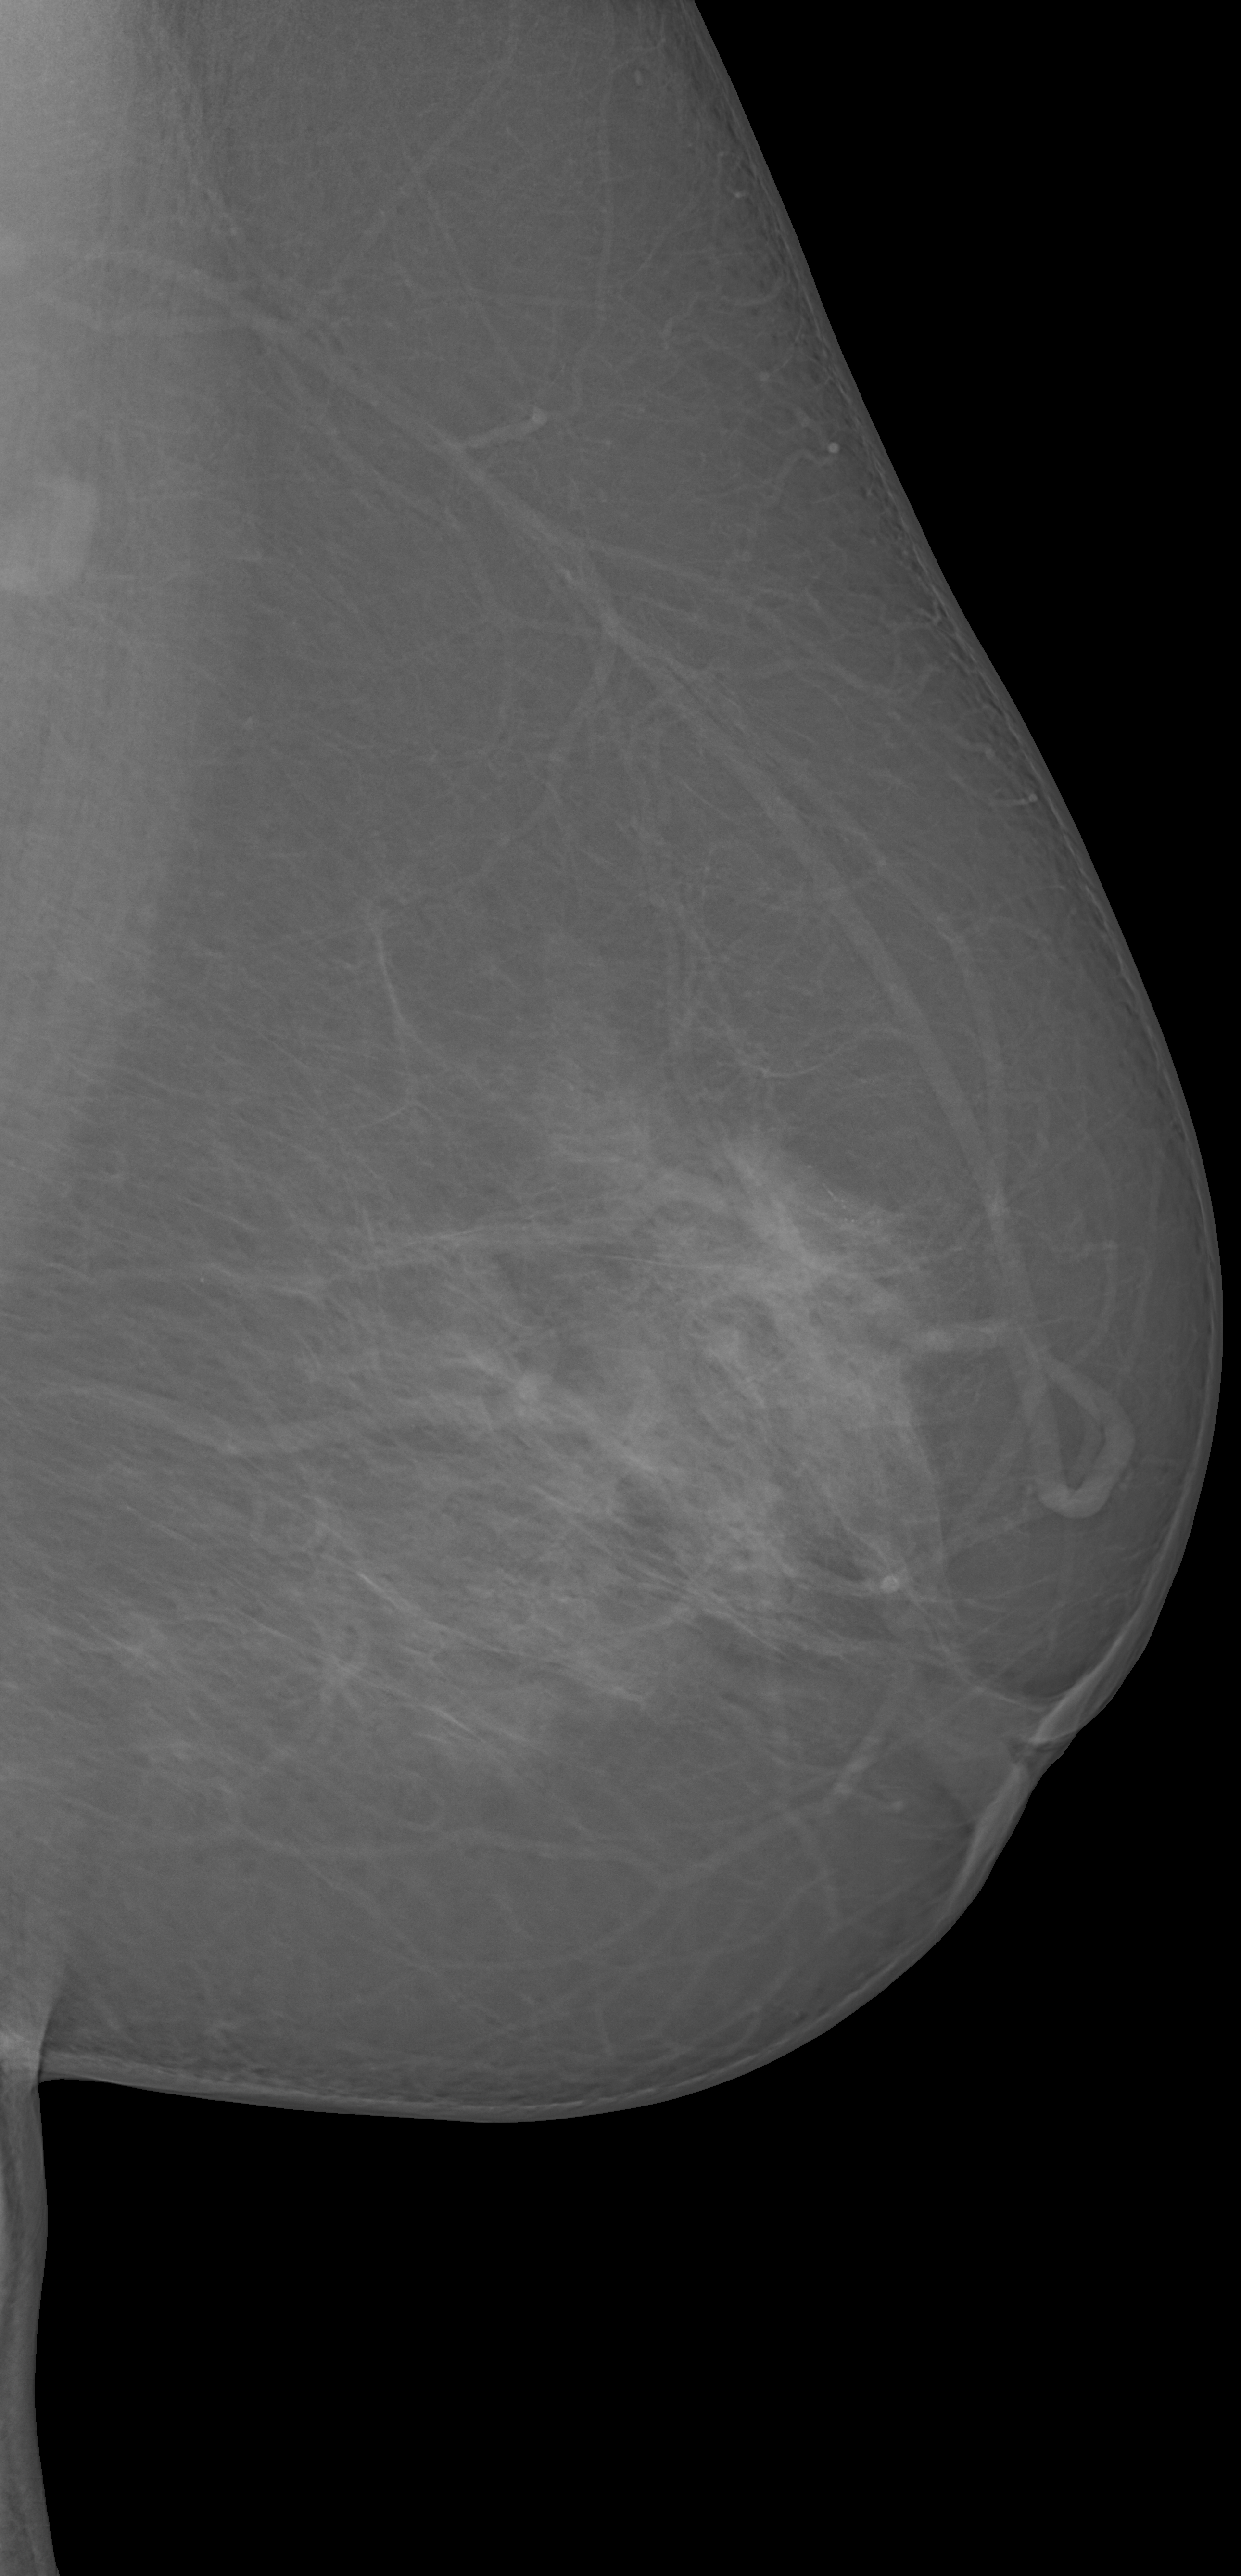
Left mediolateral oblique (MLO) mammogram.
The image comes from a Philips system.
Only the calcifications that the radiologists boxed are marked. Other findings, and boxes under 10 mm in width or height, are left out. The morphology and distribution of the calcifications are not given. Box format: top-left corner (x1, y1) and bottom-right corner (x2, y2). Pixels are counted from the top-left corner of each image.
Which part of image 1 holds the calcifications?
Marked in image 1: microcalcifications, at {"x1": 777, "y1": 1152, "x2": 886, "y2": 1248}.
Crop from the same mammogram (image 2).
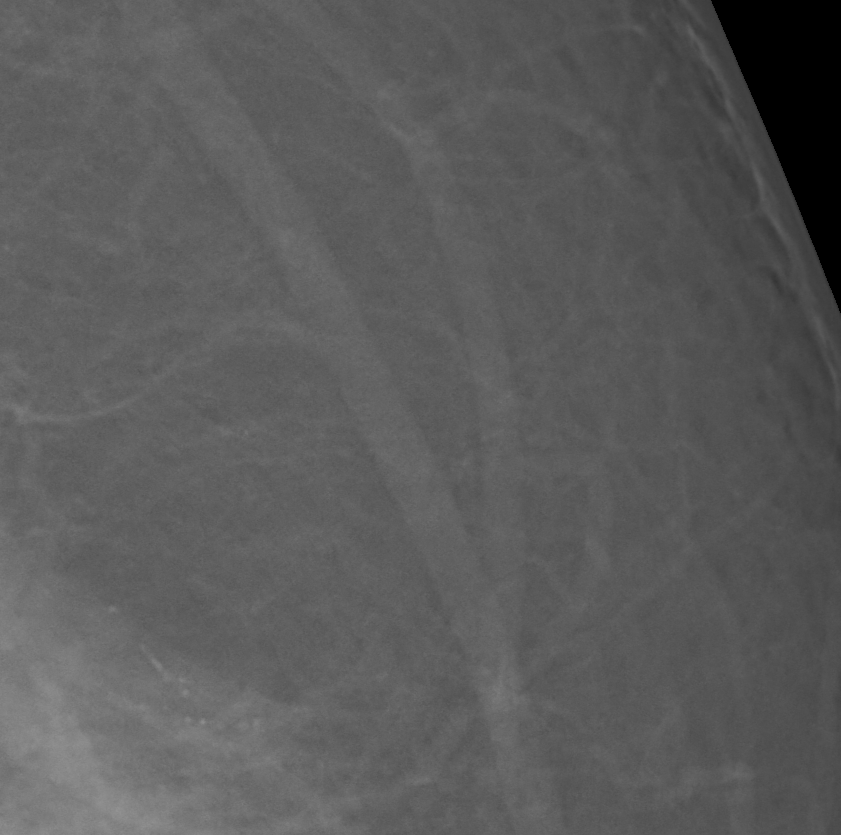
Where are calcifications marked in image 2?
In image 2, one box marks microcalcifications, at {"x1": 45, "y1": 579, "x2": 273, "y2": 779}.